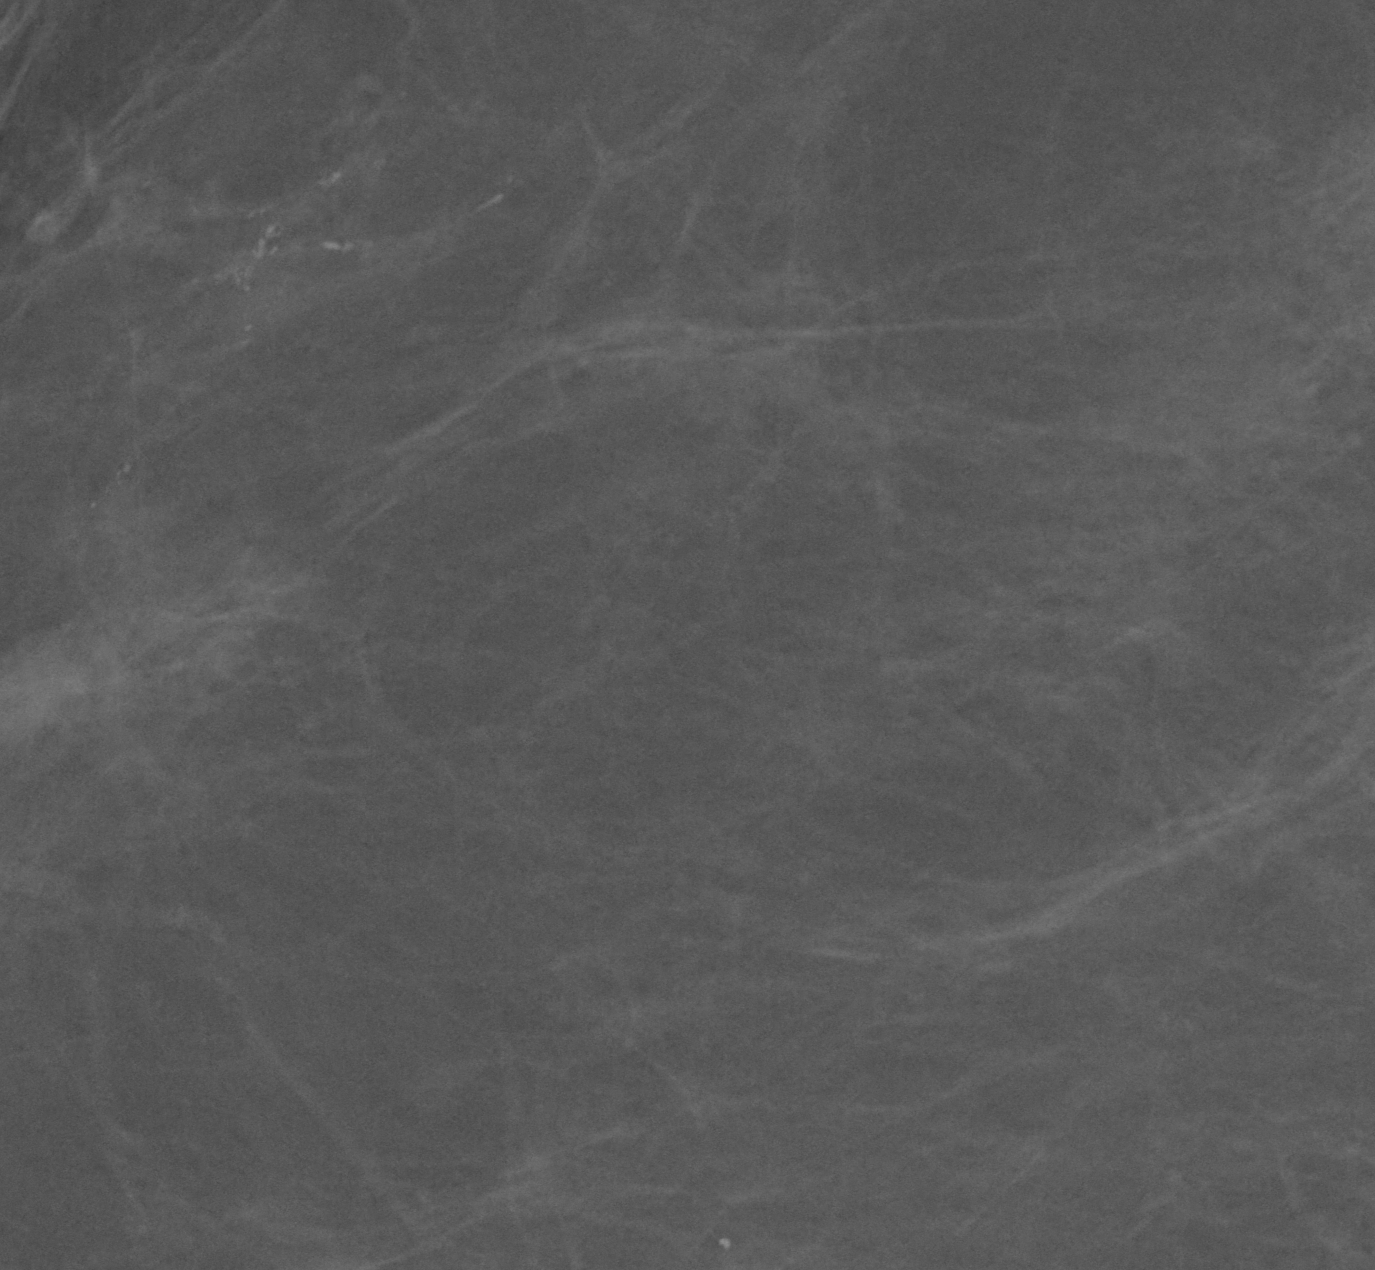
Cropped detail of a digital mammogram.
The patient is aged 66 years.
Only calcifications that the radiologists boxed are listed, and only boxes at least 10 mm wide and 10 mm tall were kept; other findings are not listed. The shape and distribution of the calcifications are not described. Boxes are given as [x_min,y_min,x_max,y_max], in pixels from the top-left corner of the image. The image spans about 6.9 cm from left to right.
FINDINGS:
The radiologists marked microcalcifications: [59,129,421,559].
The box measures about 18 x 22 mm (width x height).